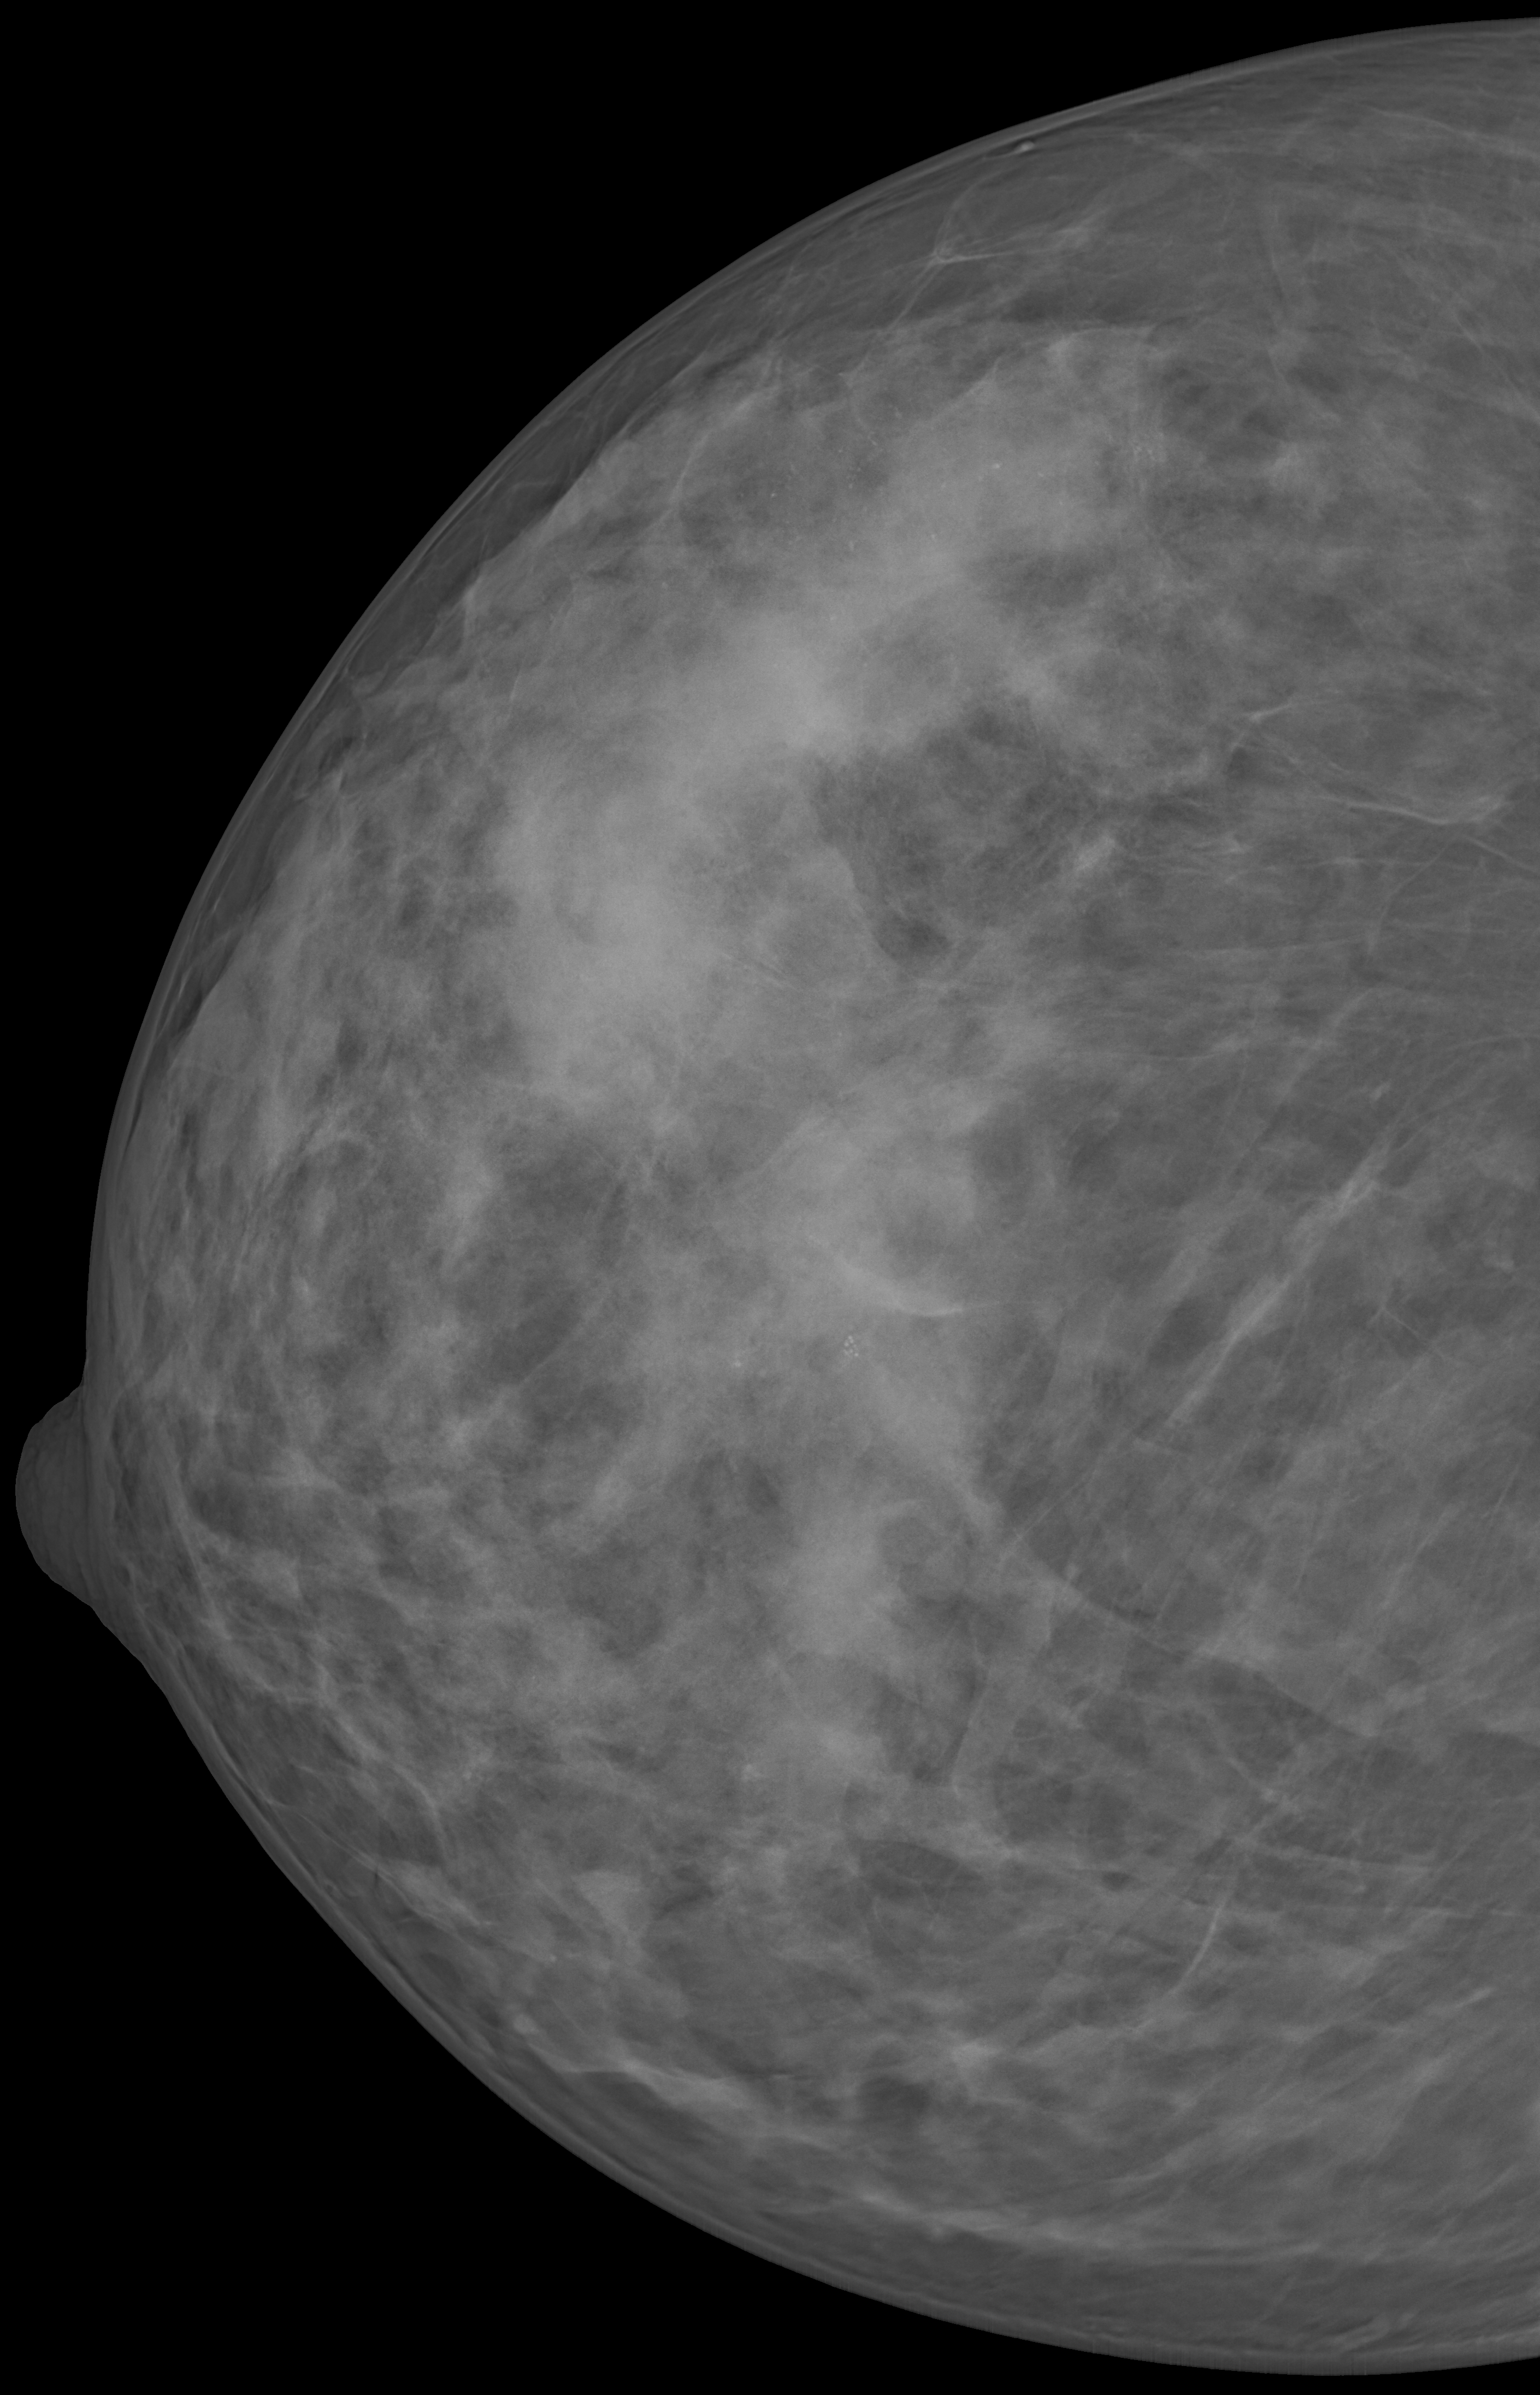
This is the CC view of the right breast.
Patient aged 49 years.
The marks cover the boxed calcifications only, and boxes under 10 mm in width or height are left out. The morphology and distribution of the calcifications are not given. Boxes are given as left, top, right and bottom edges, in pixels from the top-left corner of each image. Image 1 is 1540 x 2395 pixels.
Marked calcifications in image 1: (left=746, top=415, right=1181, bottom=659)
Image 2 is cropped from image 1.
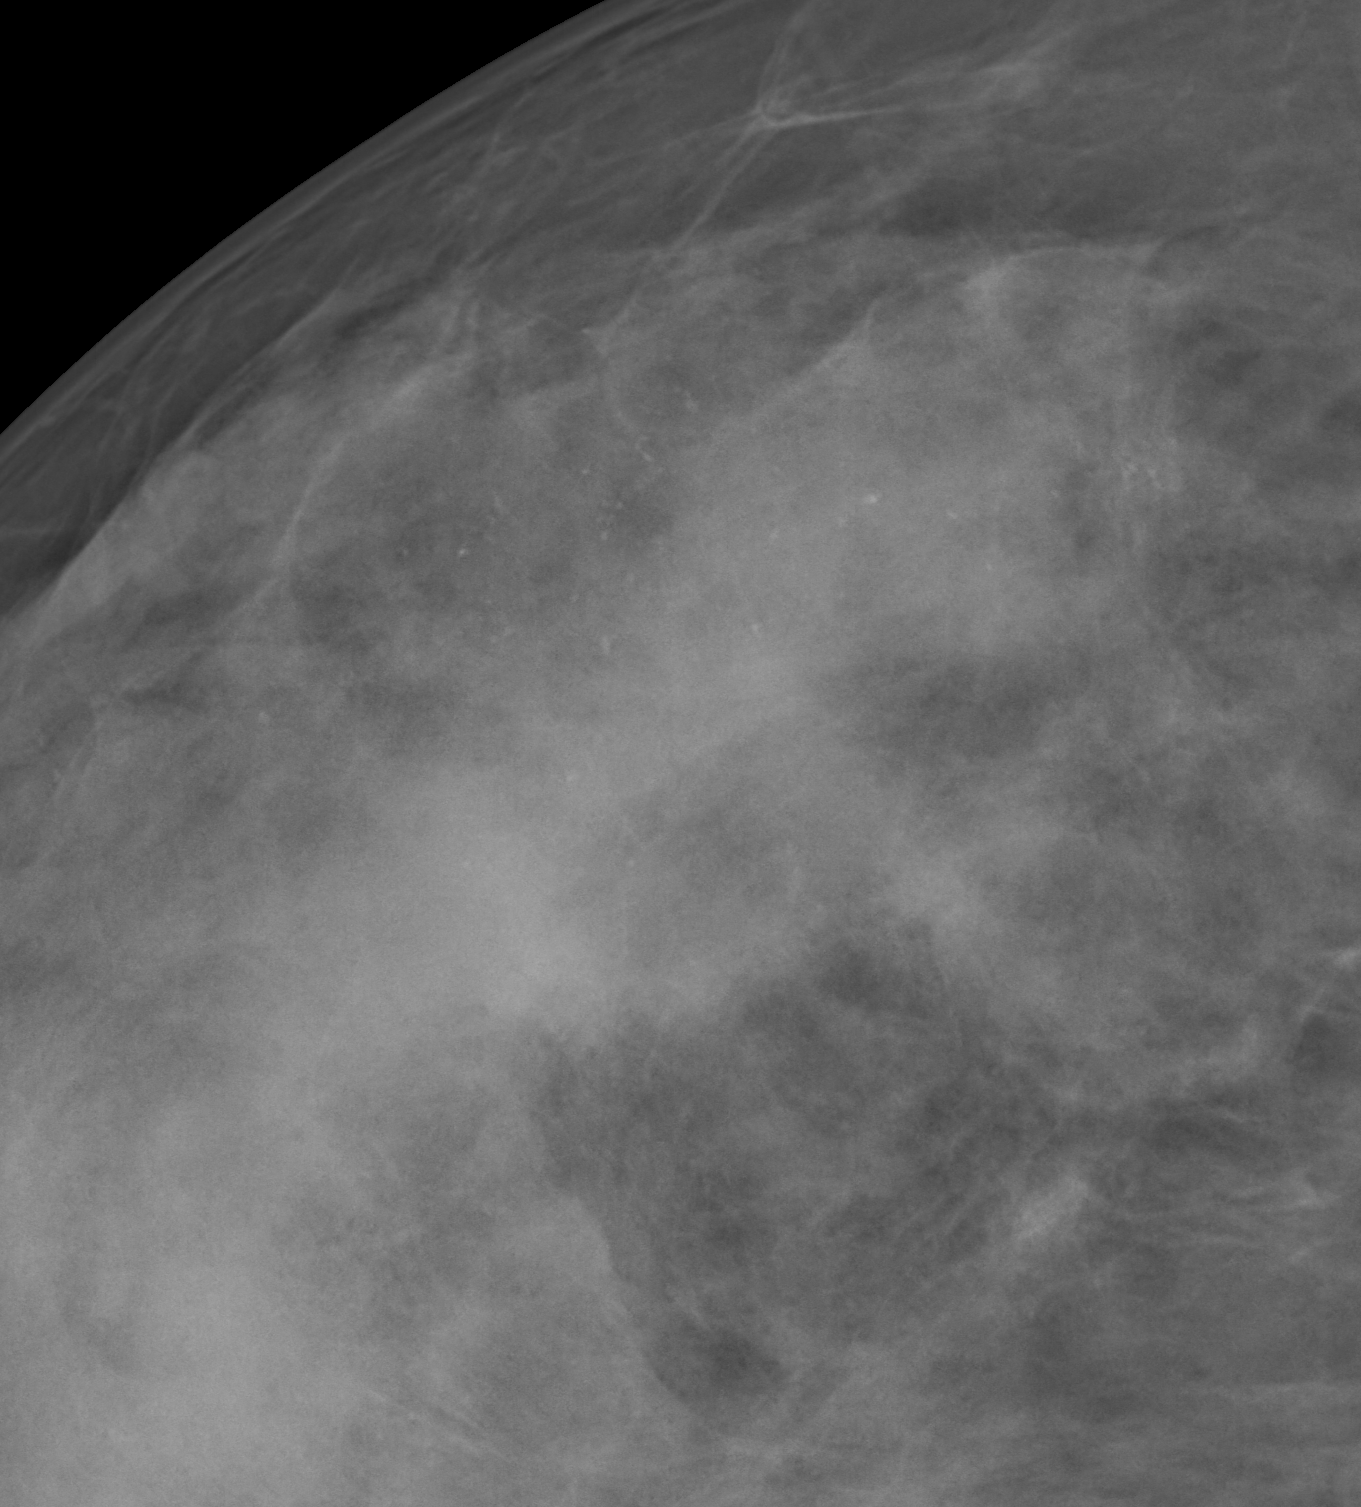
Marked calcifications in image 2: (left=412, top=405, right=1208, bottom=853)